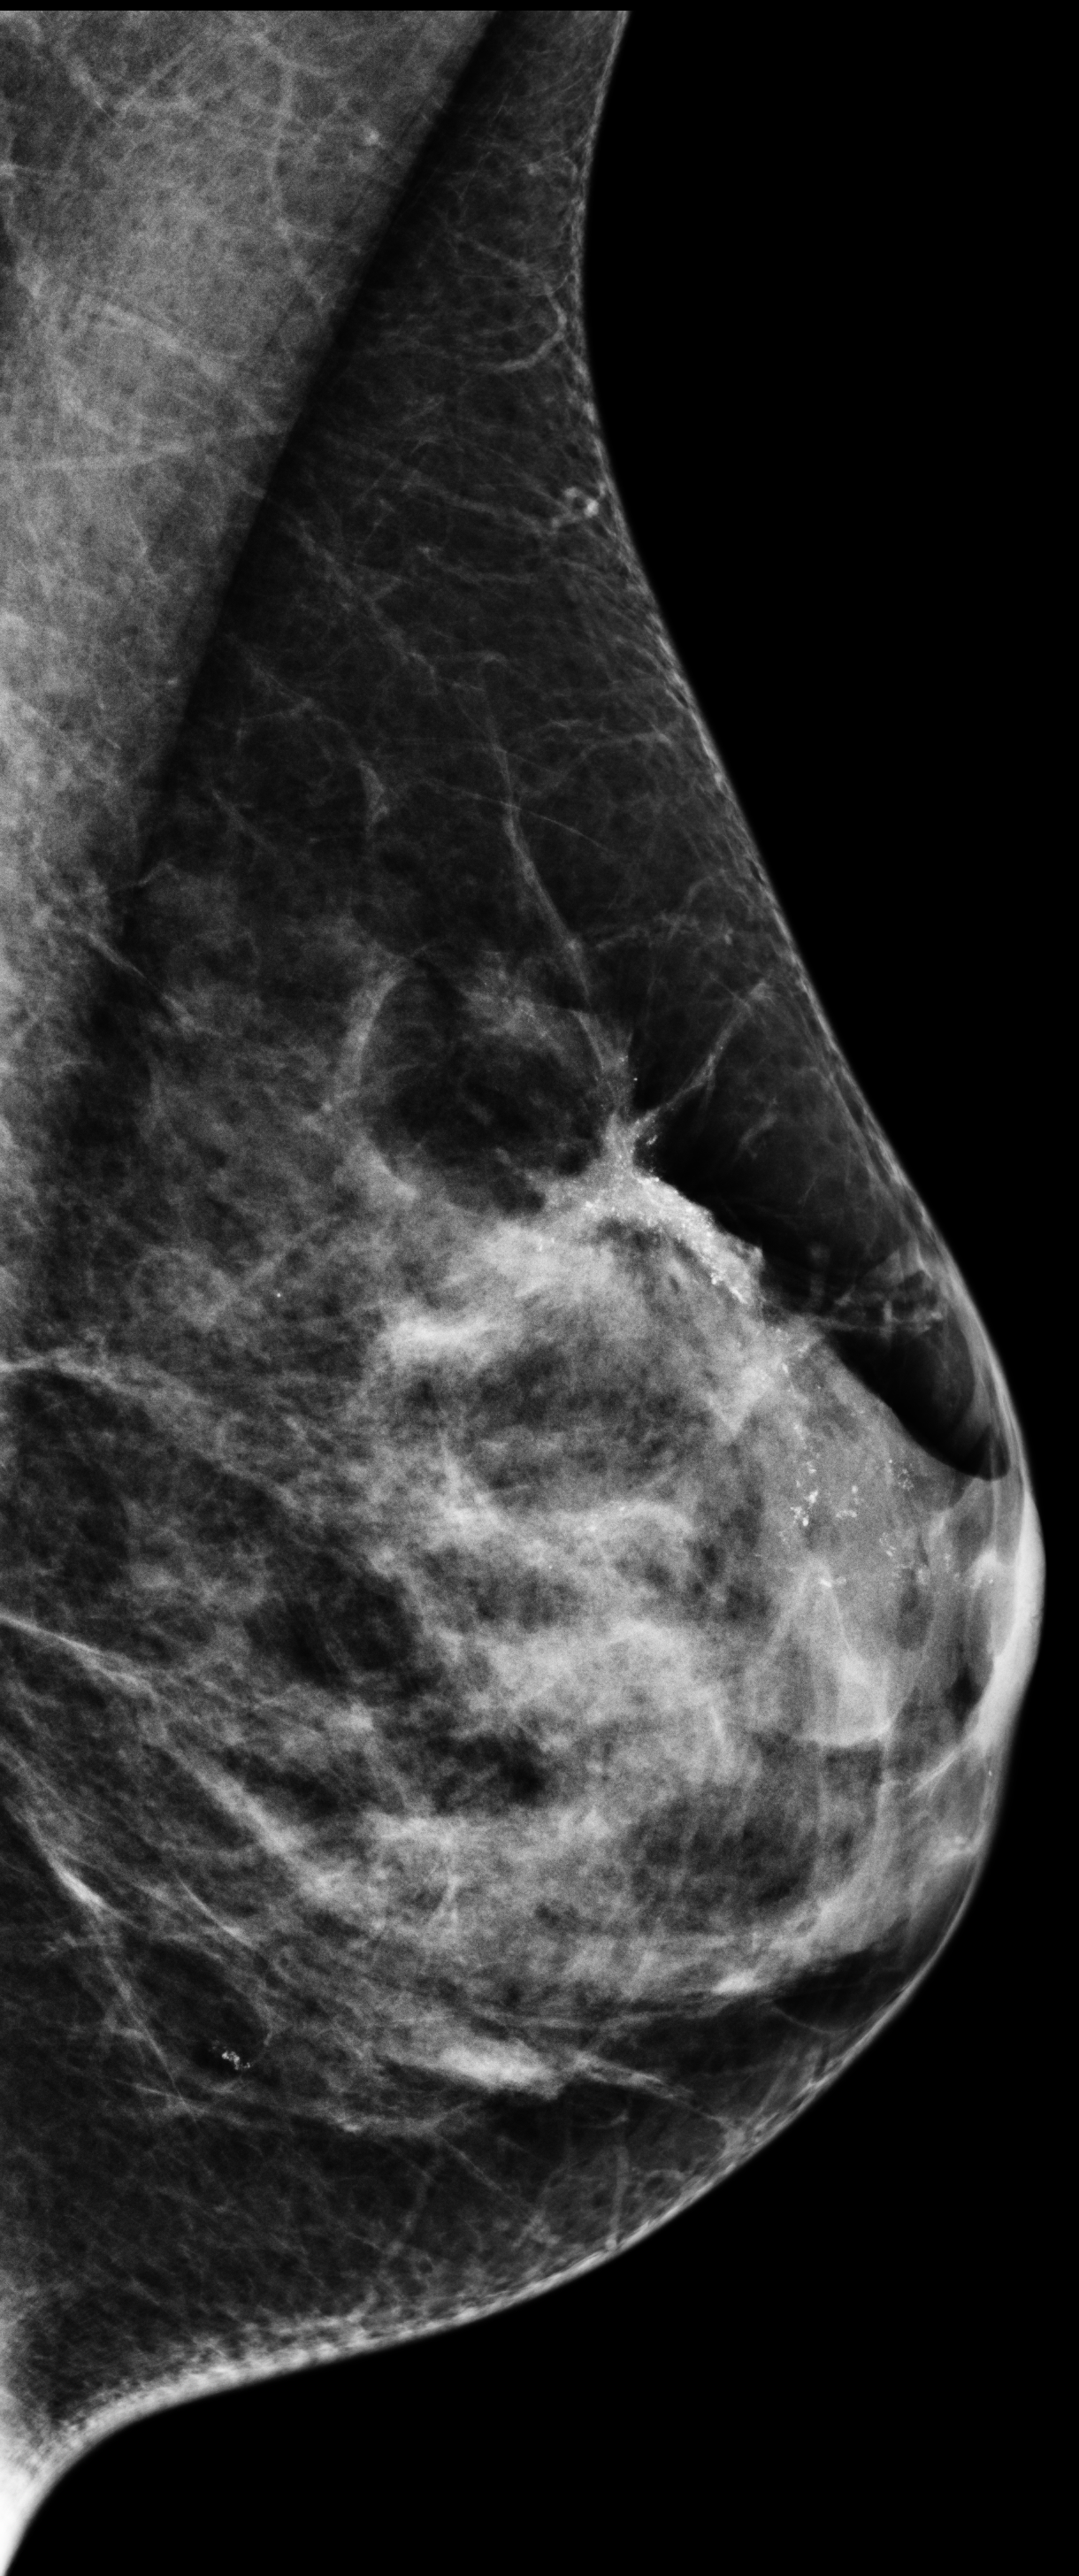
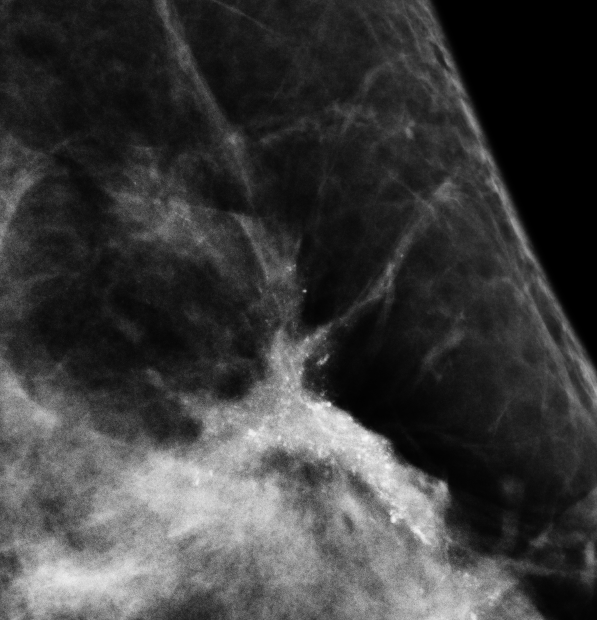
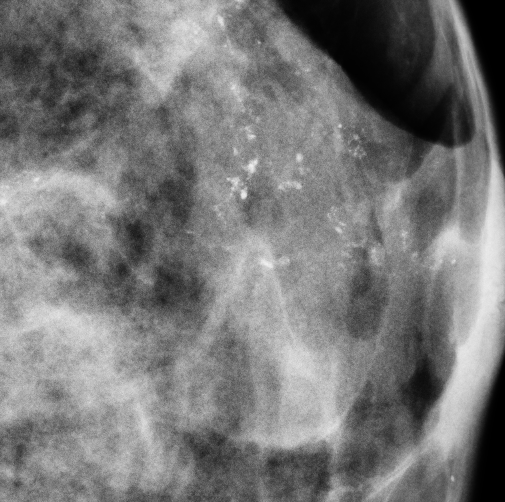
Examination: mammography. Left breast, mediolateral oblique view.
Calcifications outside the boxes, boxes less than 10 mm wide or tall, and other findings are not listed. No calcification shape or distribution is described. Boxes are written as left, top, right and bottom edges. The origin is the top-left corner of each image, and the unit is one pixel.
In image 1, two boxes mark calcifications, at (left=496, top=1104, right=784, bottom=1307) and (left=783, top=1391, right=971, bottom=1616).
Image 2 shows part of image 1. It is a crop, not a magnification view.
The marked calcifications lie within (left=147, top=319, right=473, bottom=548) in image 2.
Image 2 contains the first of the boxes listed for image 1.
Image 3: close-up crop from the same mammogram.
Marked in image 3: calcifications, at (left=218, top=47, right=431, bottom=301).
Image 3 contains the second of the boxes listed for image 1.